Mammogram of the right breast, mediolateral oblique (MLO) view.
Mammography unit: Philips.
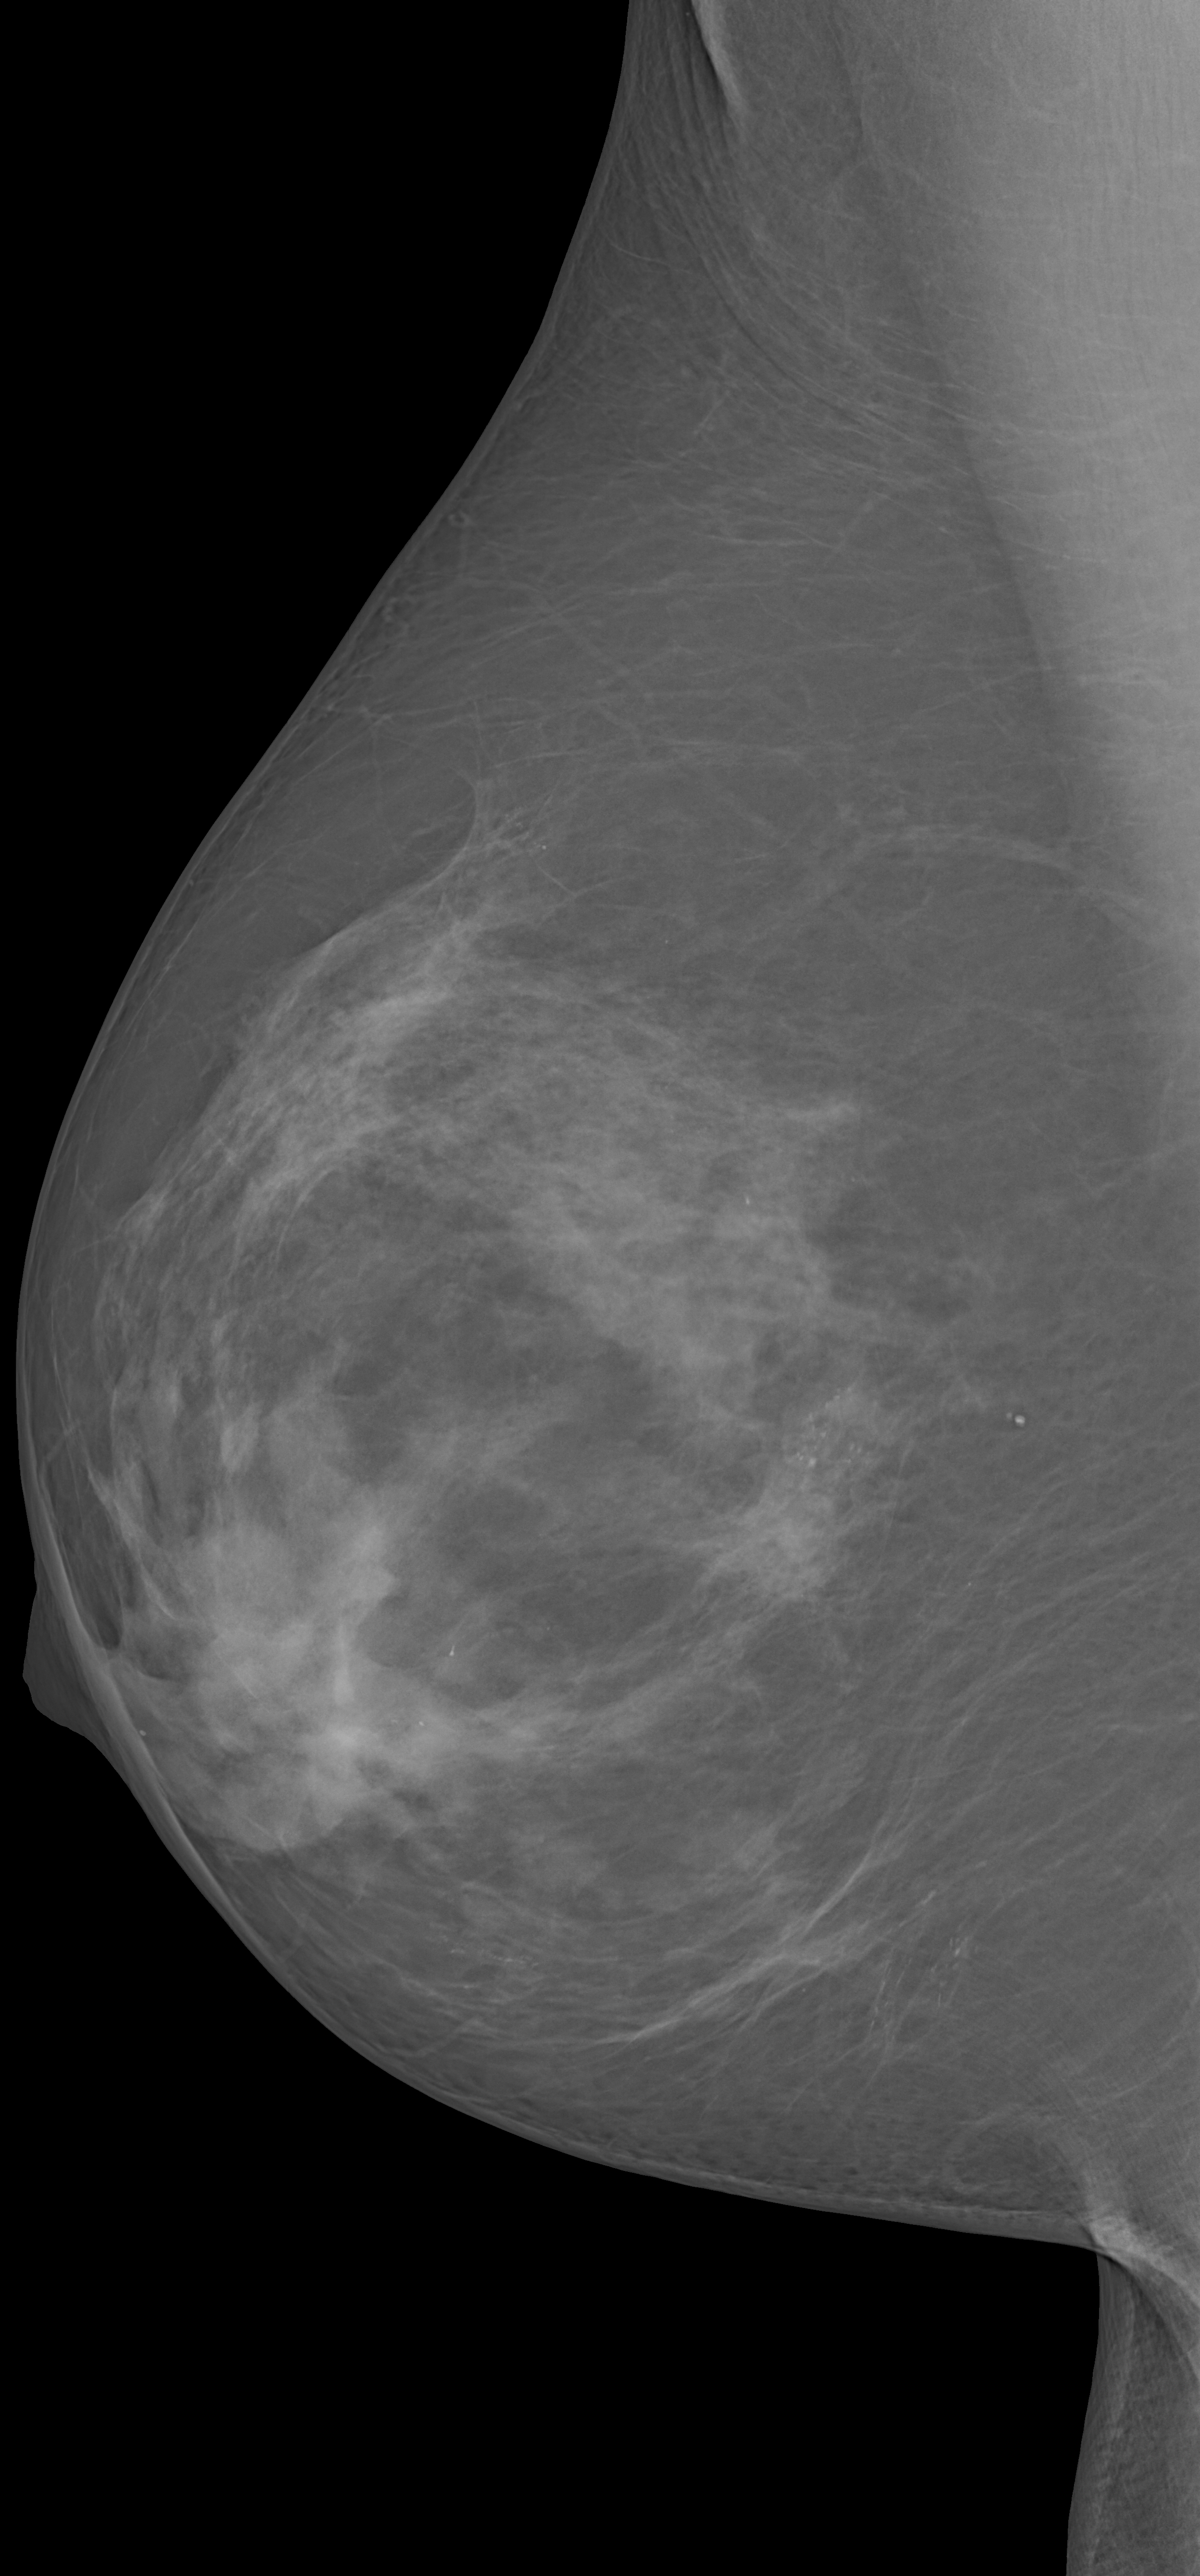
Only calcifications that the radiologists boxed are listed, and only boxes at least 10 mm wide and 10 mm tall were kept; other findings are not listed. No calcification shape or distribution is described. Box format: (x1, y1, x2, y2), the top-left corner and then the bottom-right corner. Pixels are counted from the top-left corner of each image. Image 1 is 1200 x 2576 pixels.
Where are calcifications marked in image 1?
Microcalcifications are marked in image 1 (one box): (385, 1854, 992, 2057).
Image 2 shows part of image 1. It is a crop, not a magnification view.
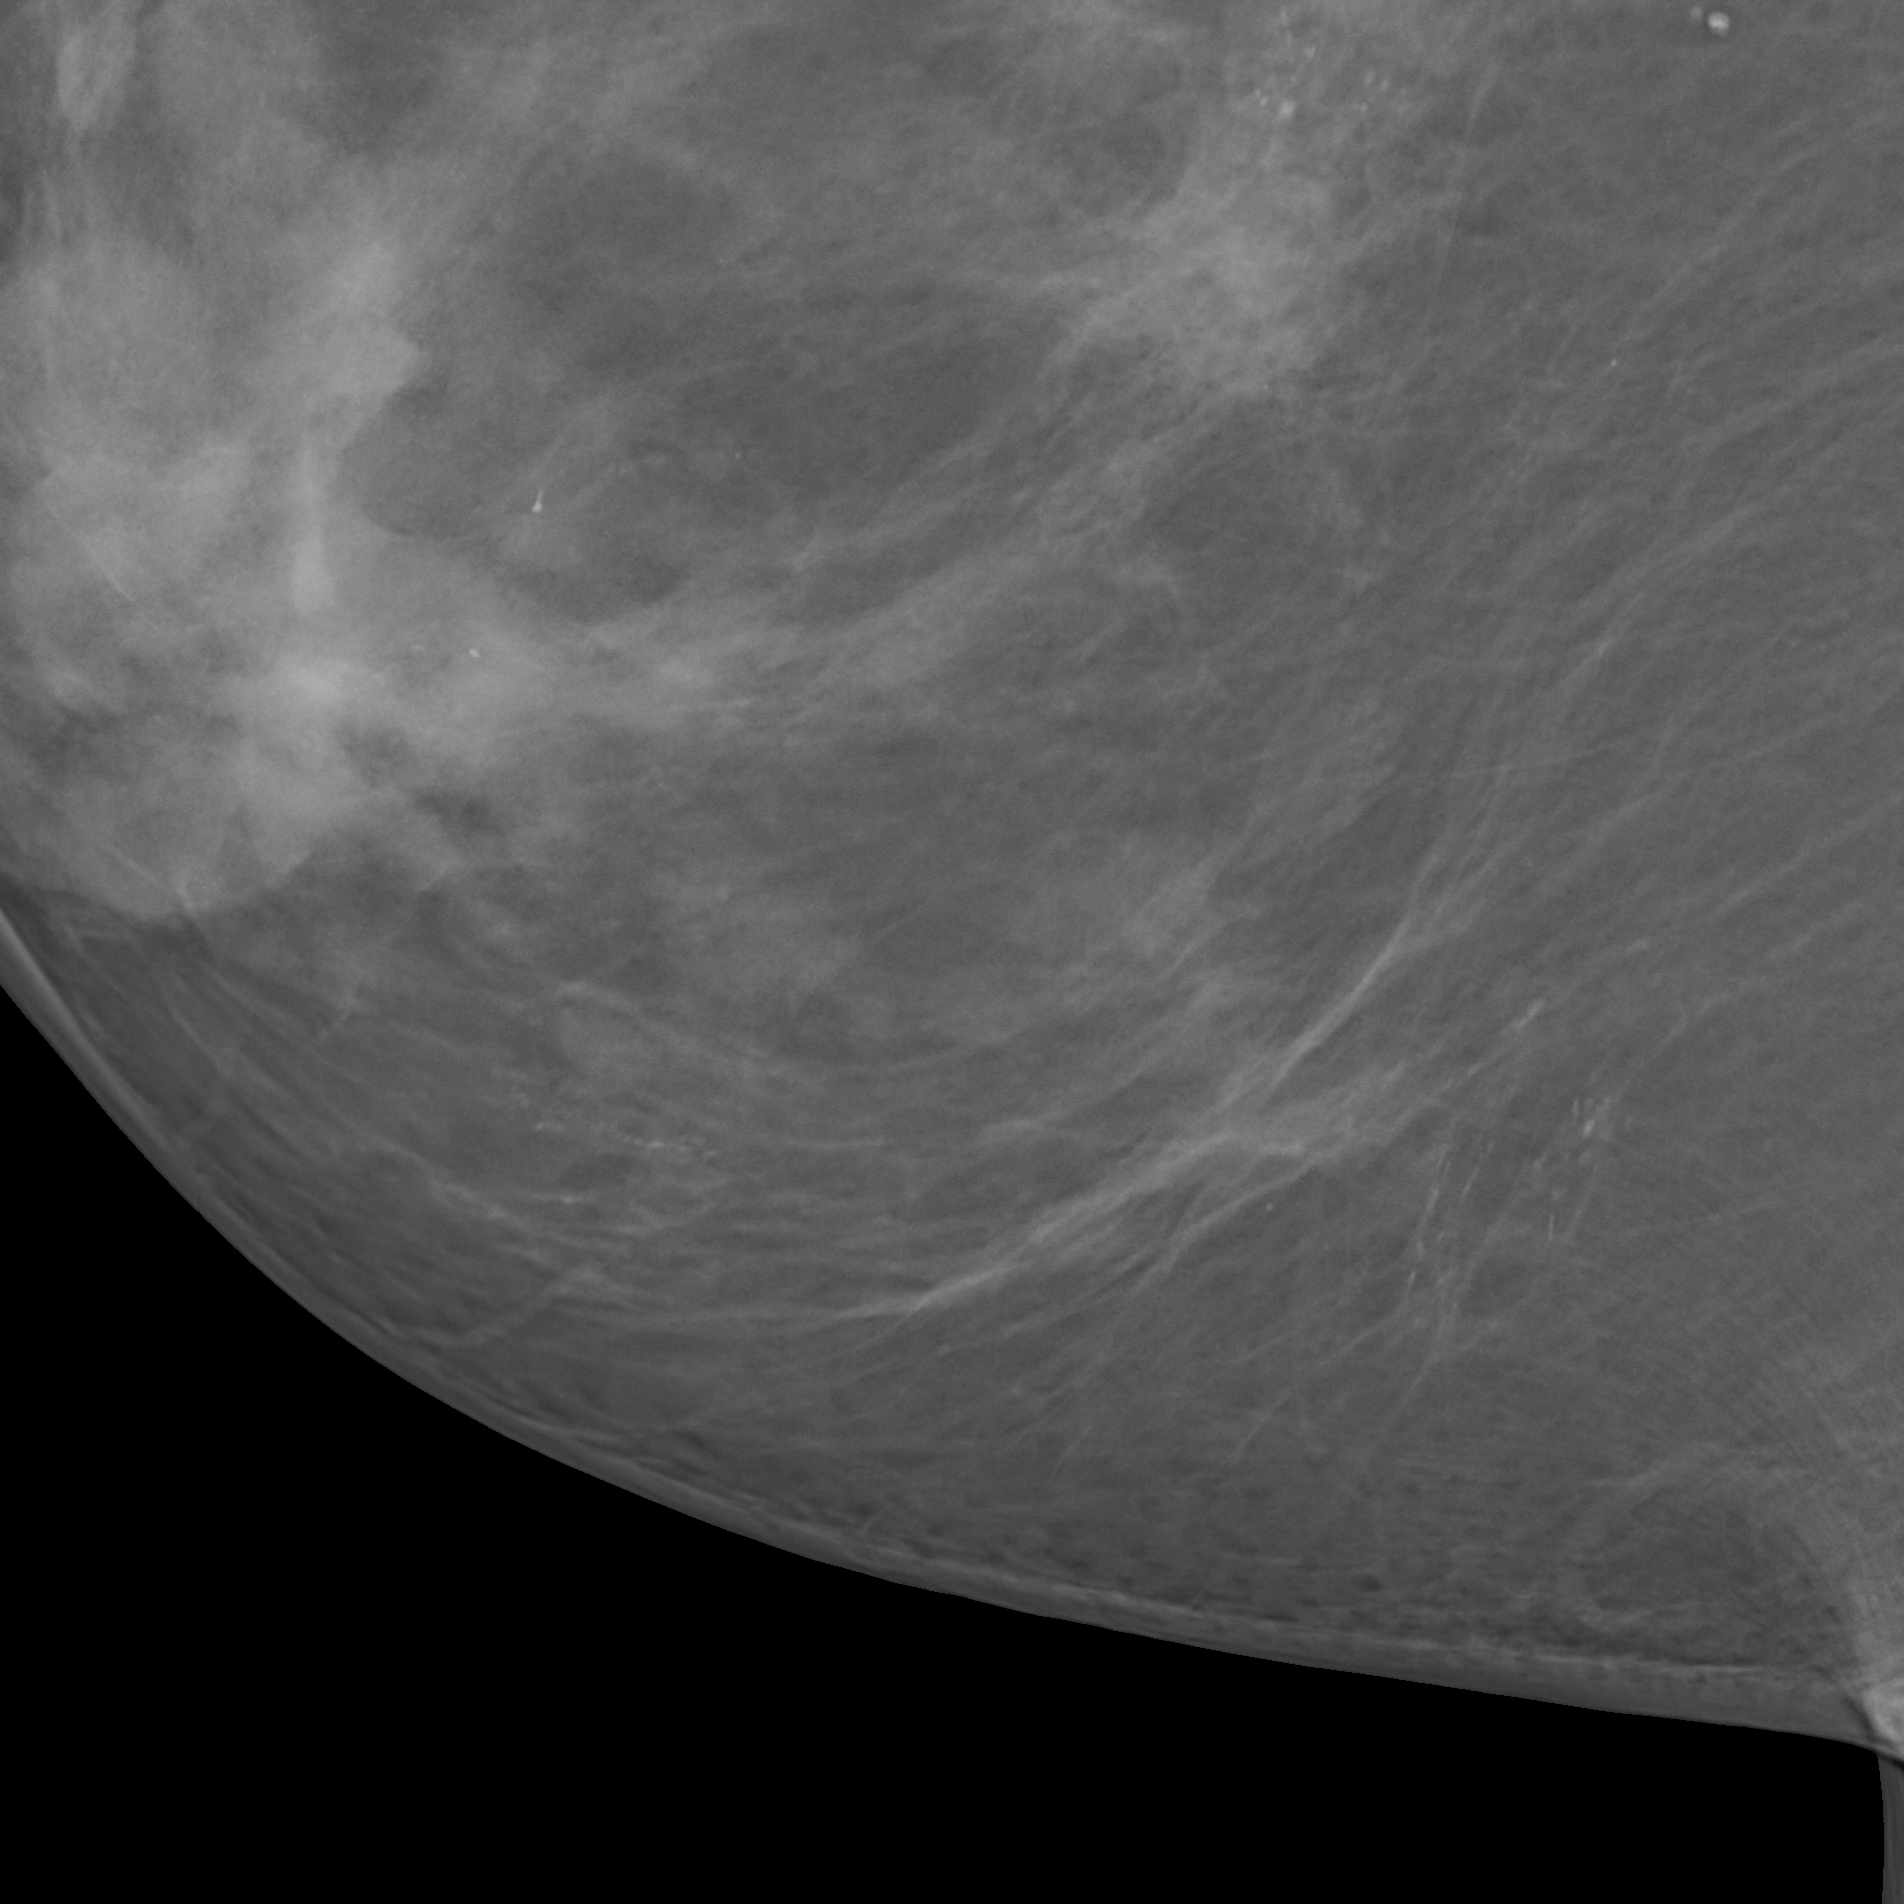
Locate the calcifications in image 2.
The radiologists marked microcalcifications in image 2: (399, 925, 1661, 1347).